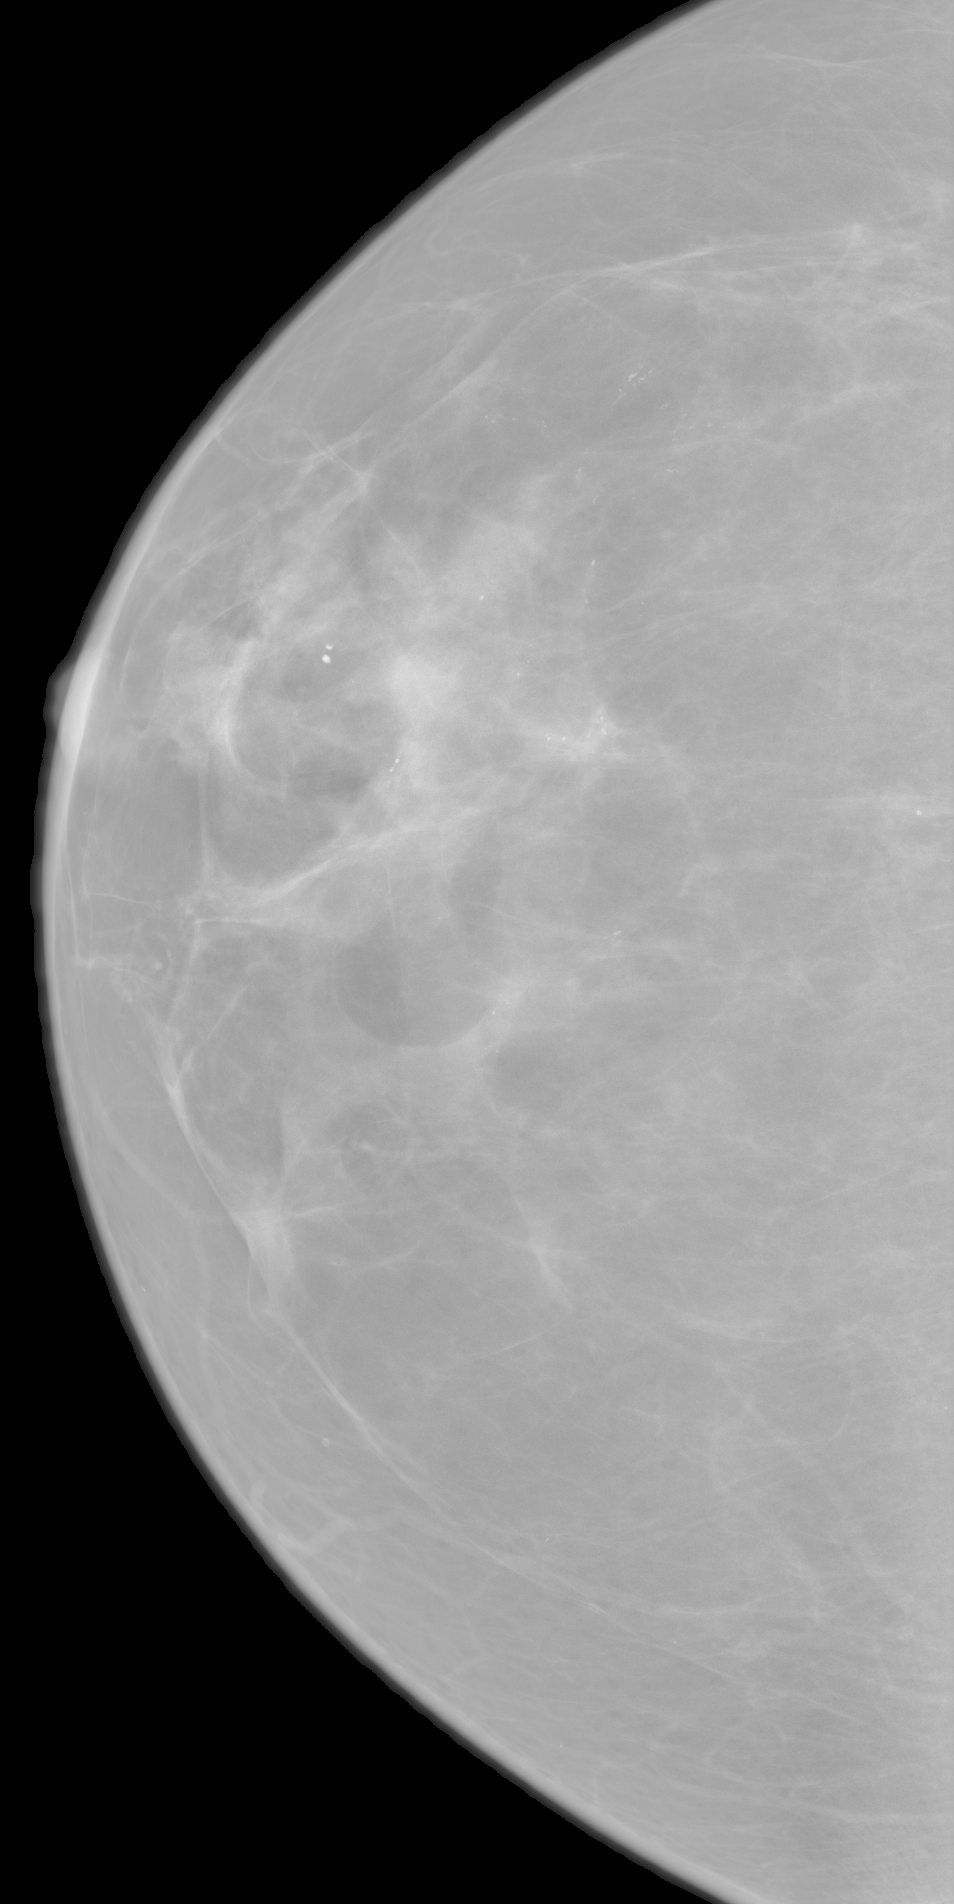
Cropped detail of a digital mammogram.
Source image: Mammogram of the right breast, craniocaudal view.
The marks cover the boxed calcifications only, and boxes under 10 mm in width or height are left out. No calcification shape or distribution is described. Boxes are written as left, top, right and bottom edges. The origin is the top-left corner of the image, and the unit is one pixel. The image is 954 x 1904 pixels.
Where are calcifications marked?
Marked: microcalcifications, at (left=346, top=319, right=760, bottom=817).